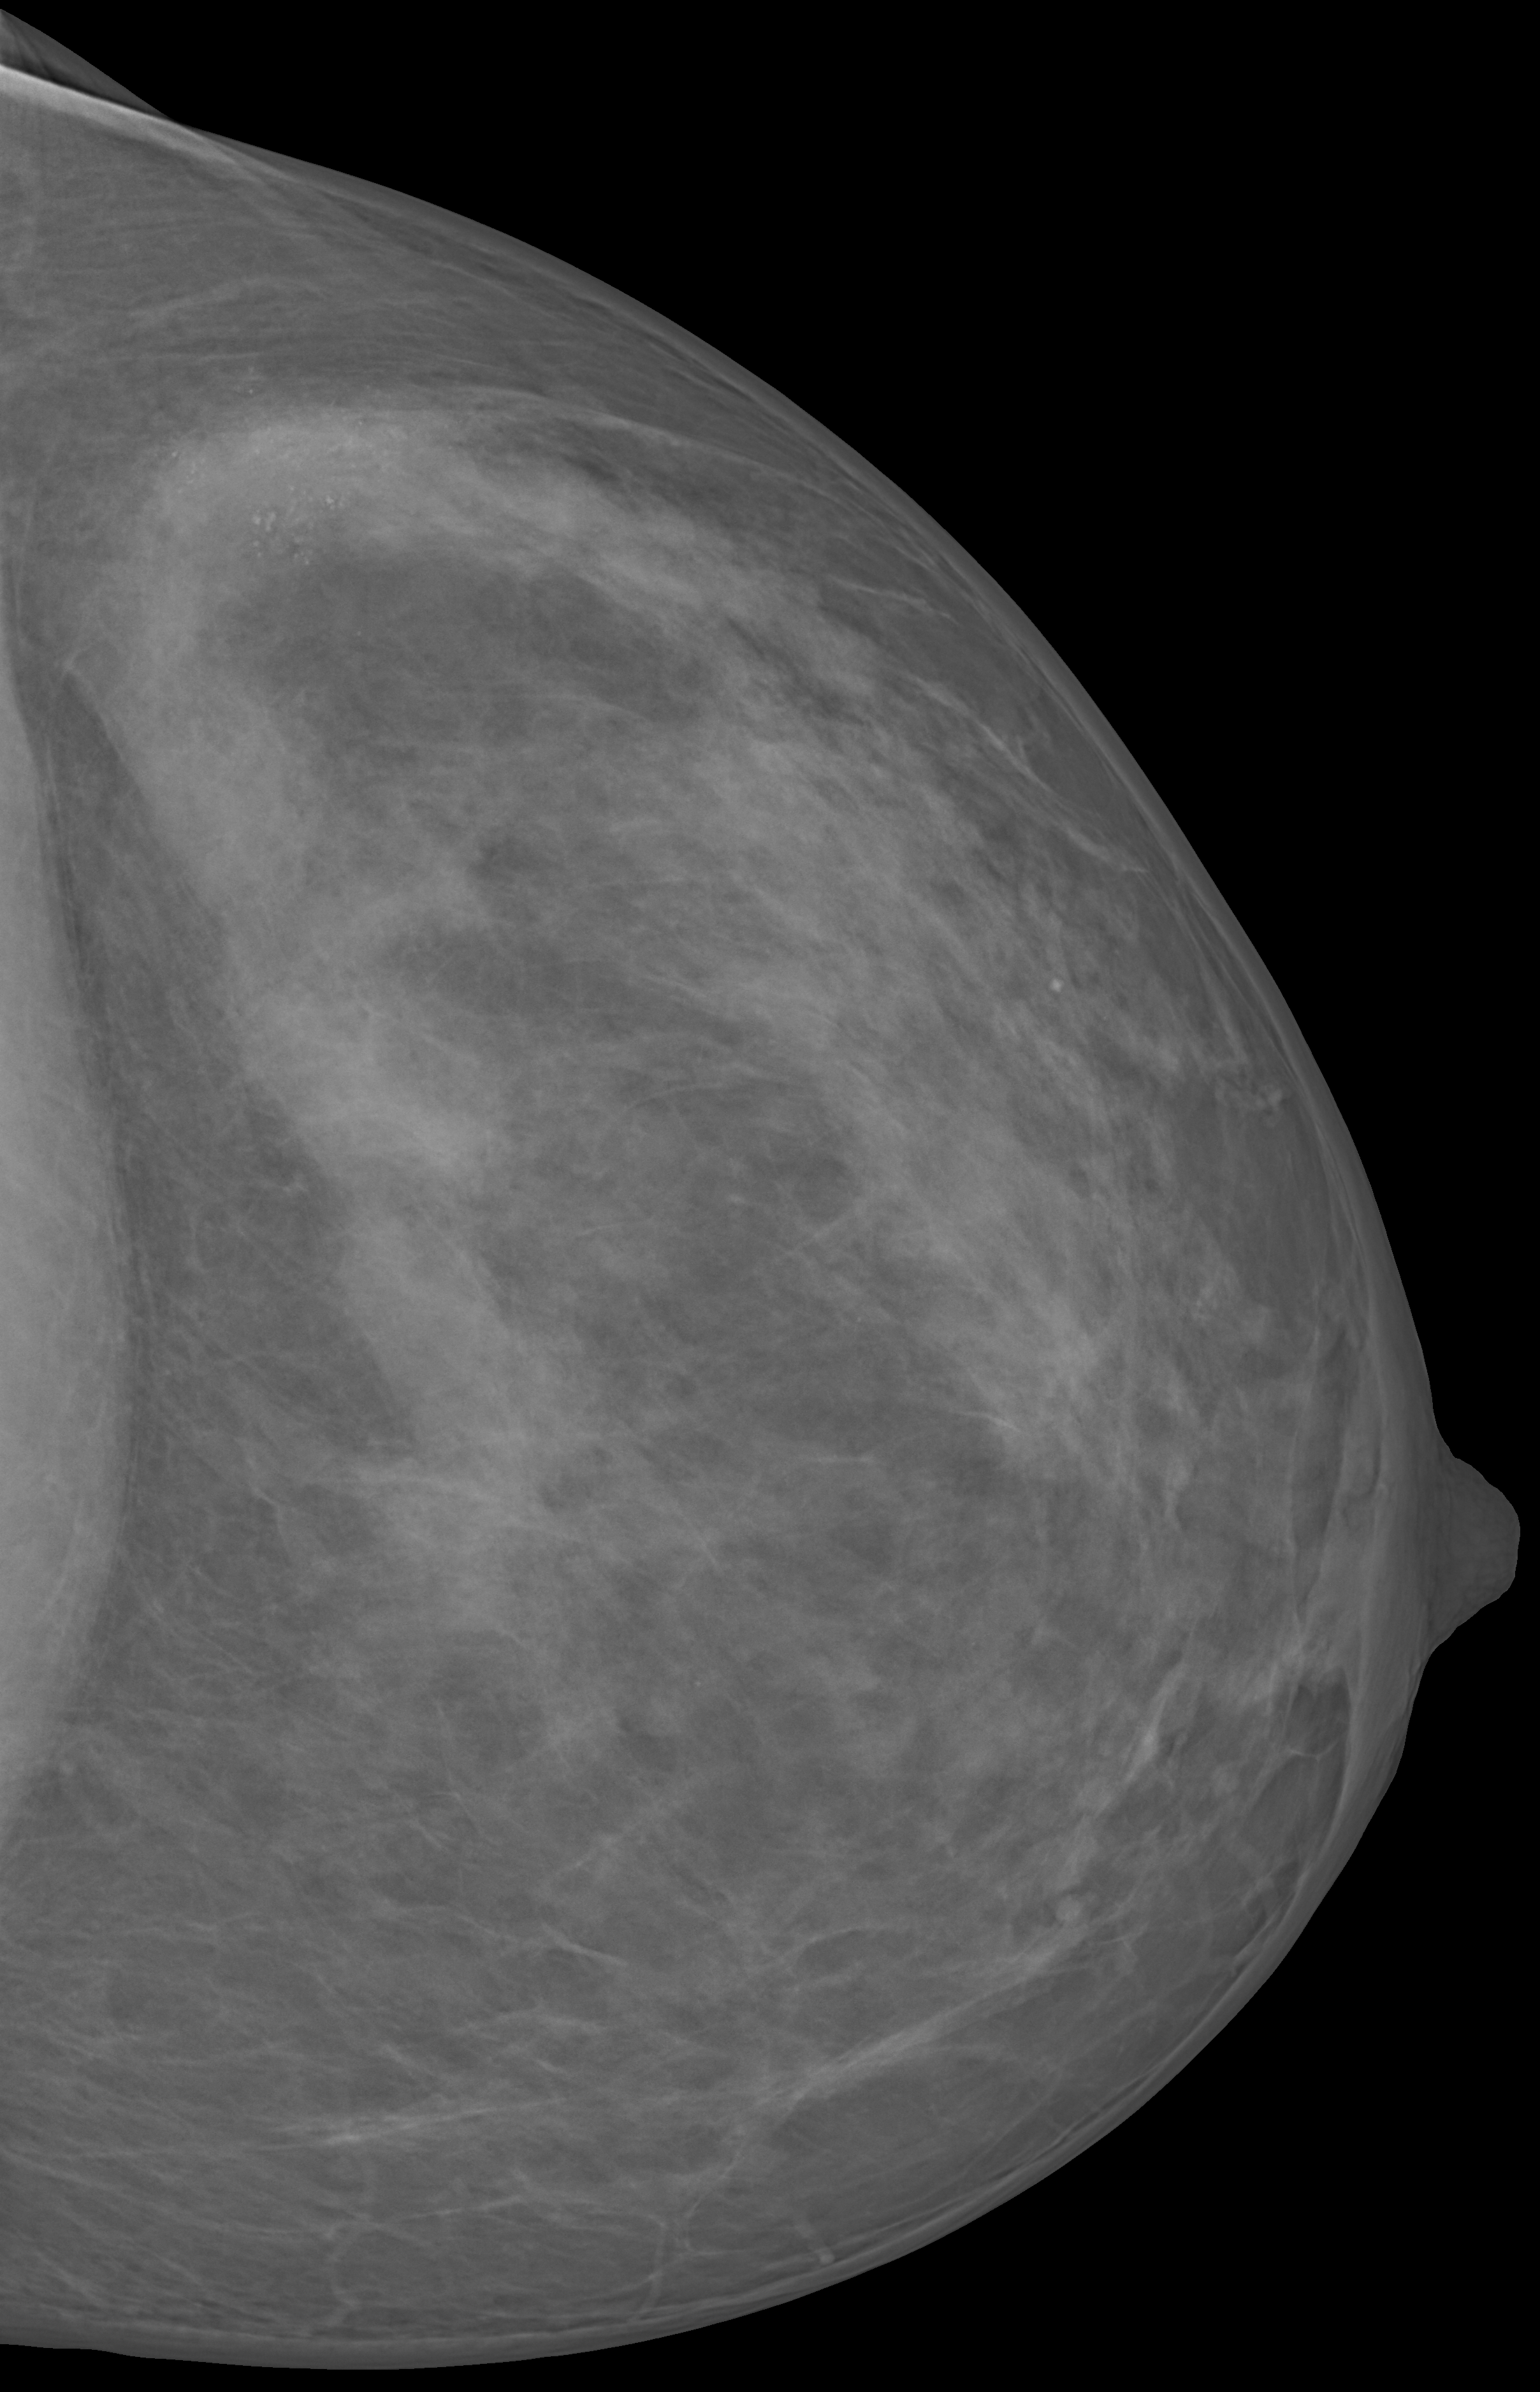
Left CC mammogram.
Mammography unit: Philips.
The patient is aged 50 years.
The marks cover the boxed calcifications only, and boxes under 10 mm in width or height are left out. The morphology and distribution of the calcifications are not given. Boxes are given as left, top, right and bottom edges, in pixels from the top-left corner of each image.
Marked in image 1: calcifications, at (left=144, top=404, right=445, bottom=569).
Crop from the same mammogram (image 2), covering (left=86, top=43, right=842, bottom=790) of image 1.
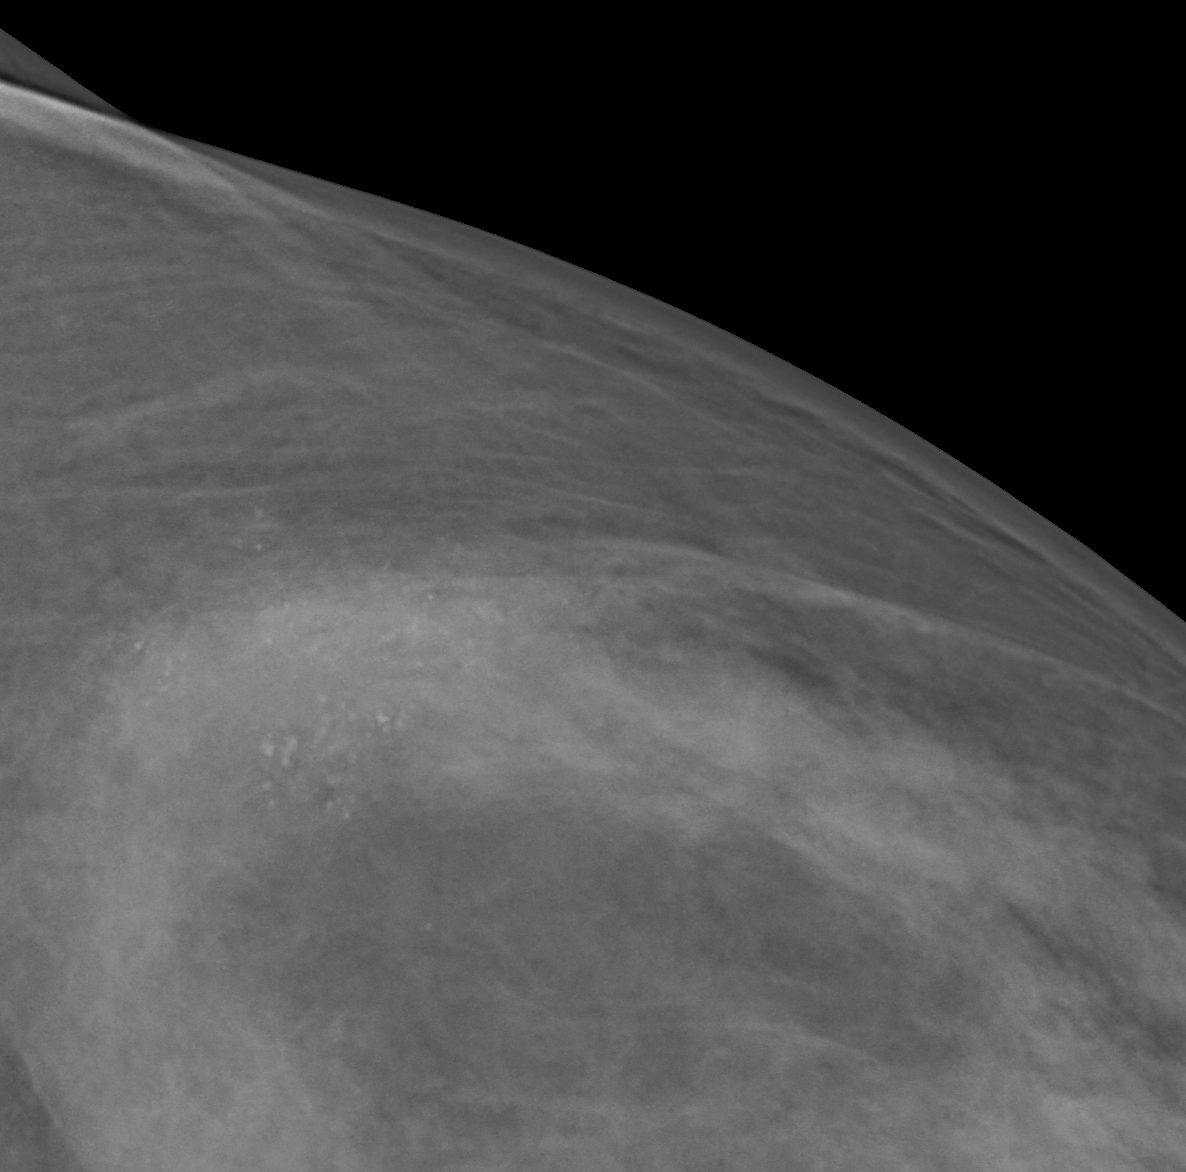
In image 2, the box around the marked calcifications lies at (left=91, top=566, right=563, bottom=825).